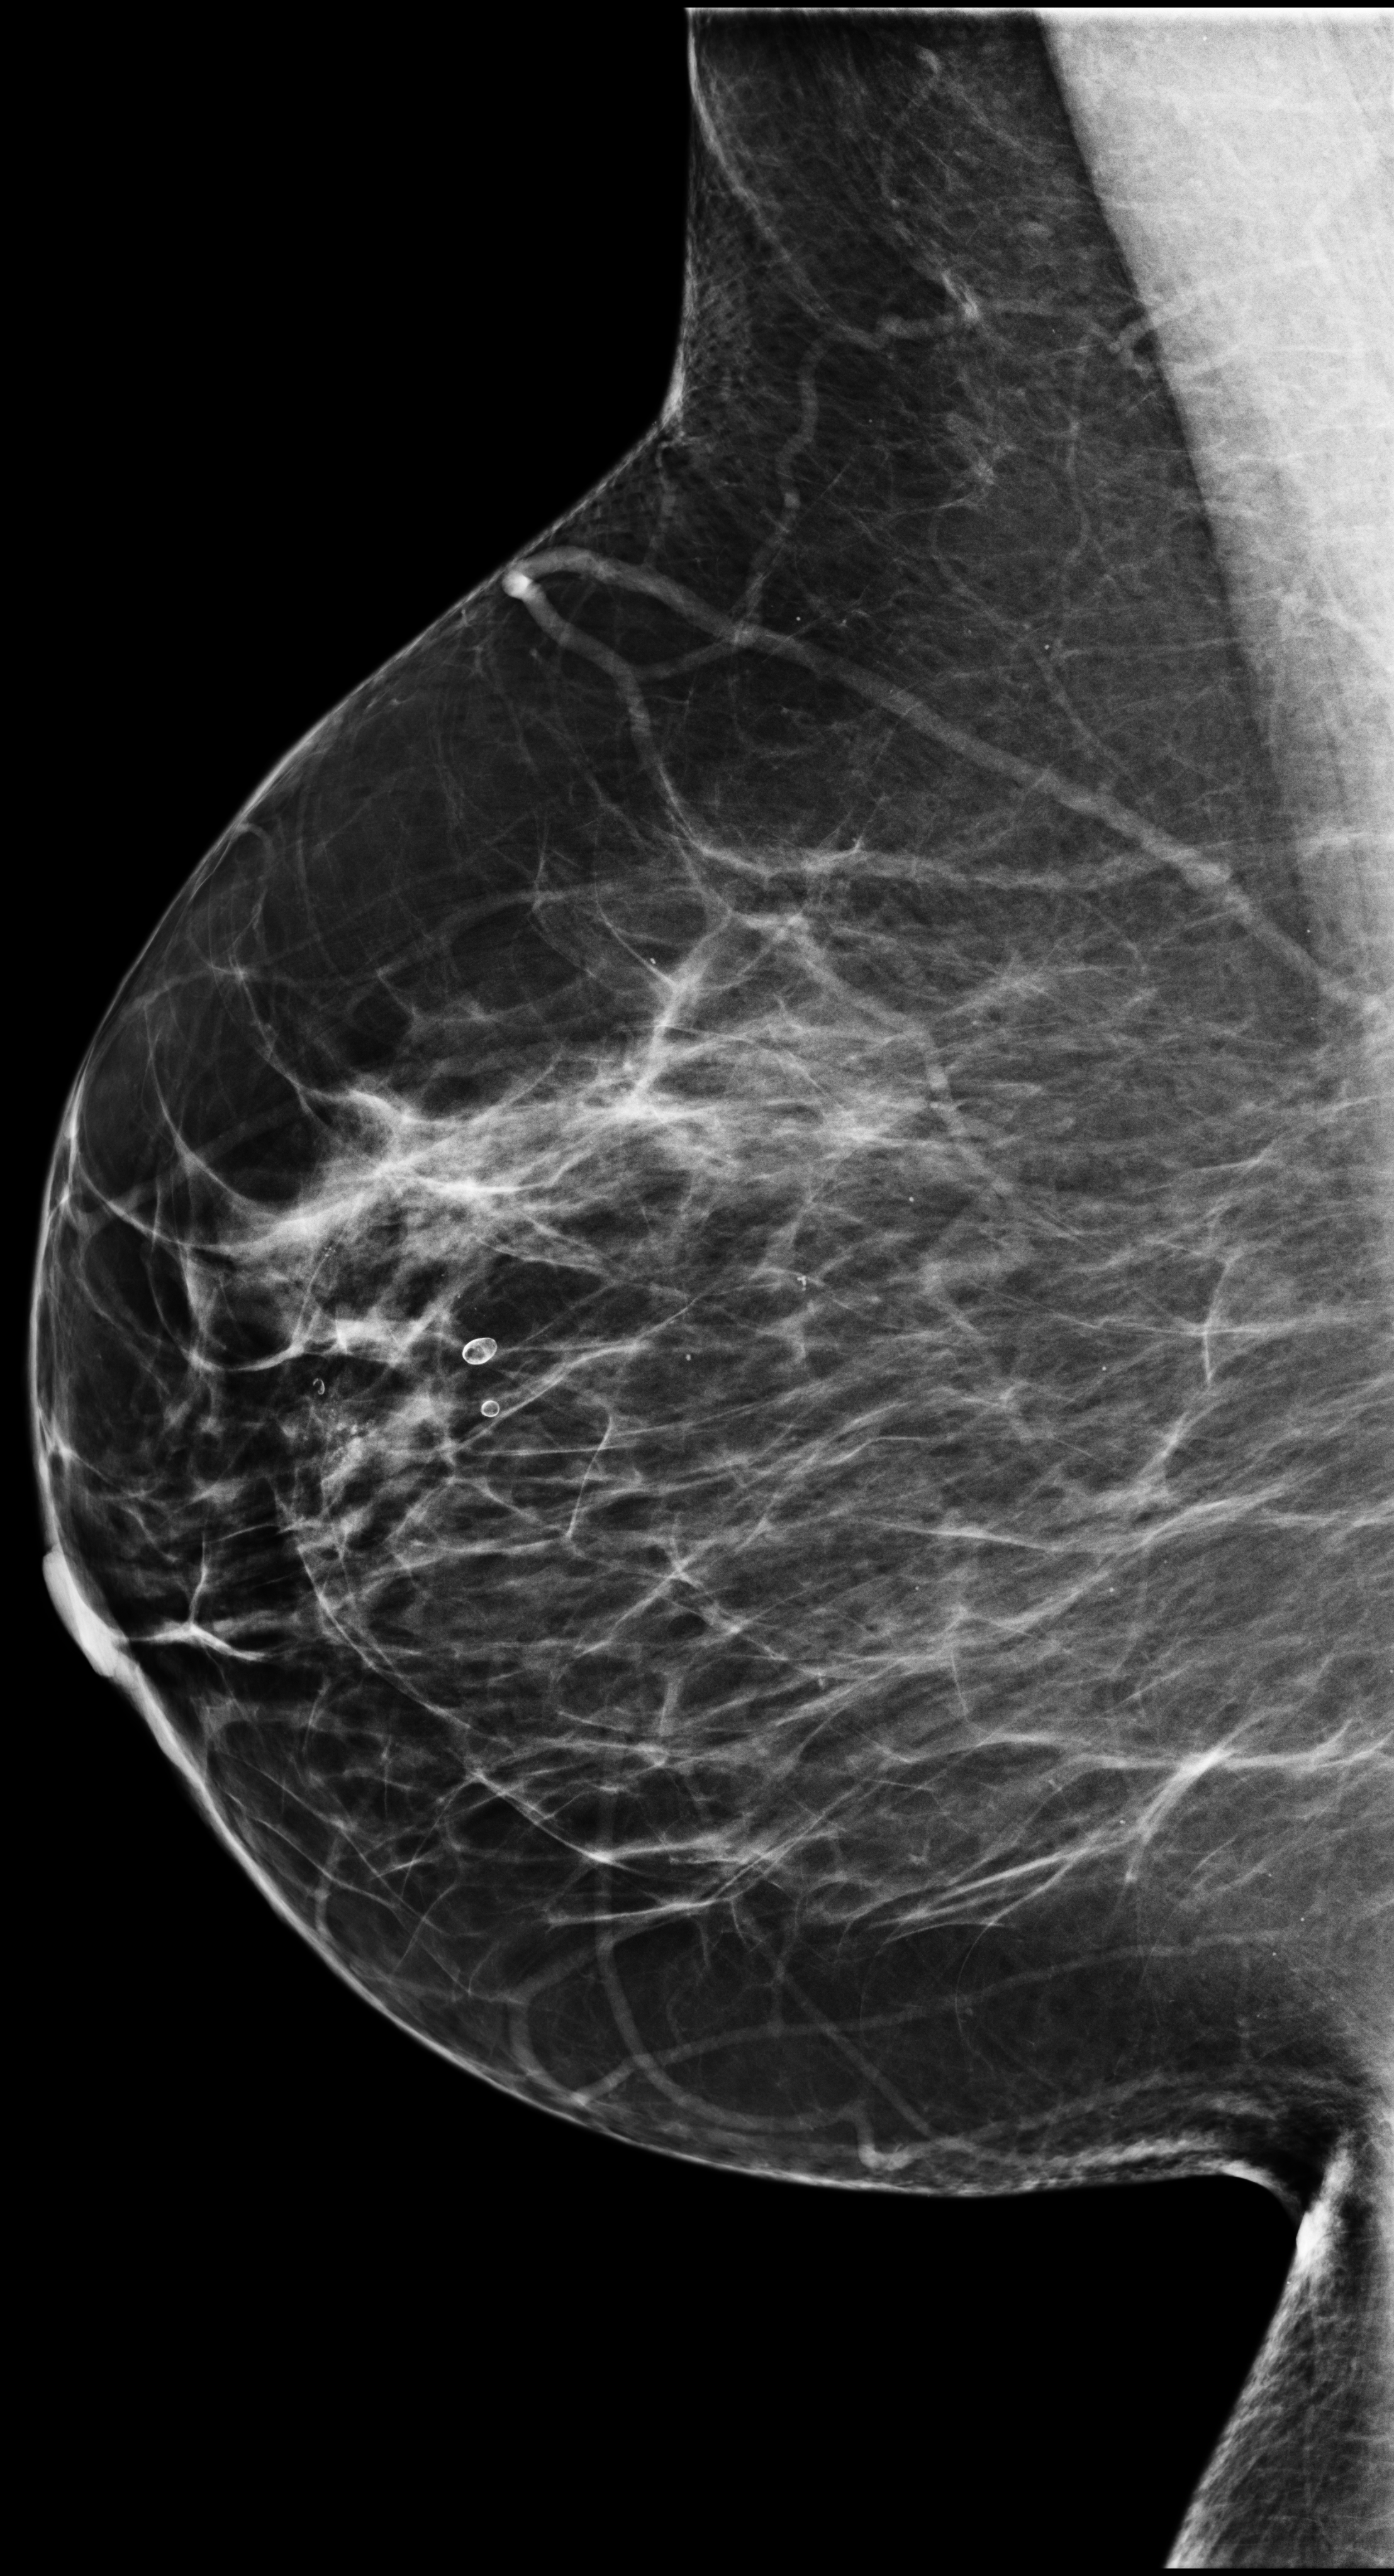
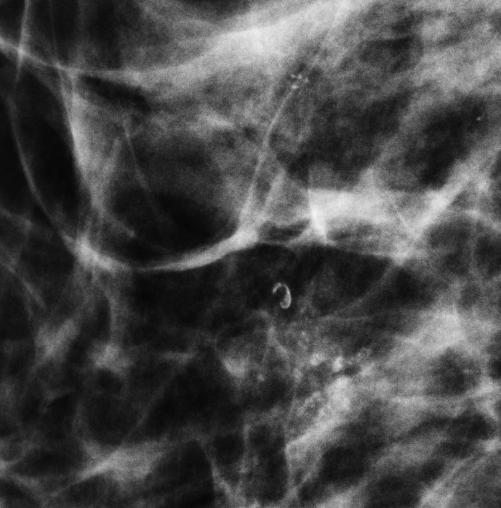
Digital mammography, right breast, mediolateral oblique projection.
Mammography unit: Hologic.
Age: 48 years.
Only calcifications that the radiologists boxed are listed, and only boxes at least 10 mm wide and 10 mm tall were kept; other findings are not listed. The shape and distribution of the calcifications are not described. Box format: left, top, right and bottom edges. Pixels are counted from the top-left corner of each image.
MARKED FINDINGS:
Microcalcifications are marked in image 1 (one box): (left=270, top=1387, right=386, bottom=1482).
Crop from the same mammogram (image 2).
Microcalcifications are marked in image 2 (one box): (left=205, top=296, right=389, bottom=448).